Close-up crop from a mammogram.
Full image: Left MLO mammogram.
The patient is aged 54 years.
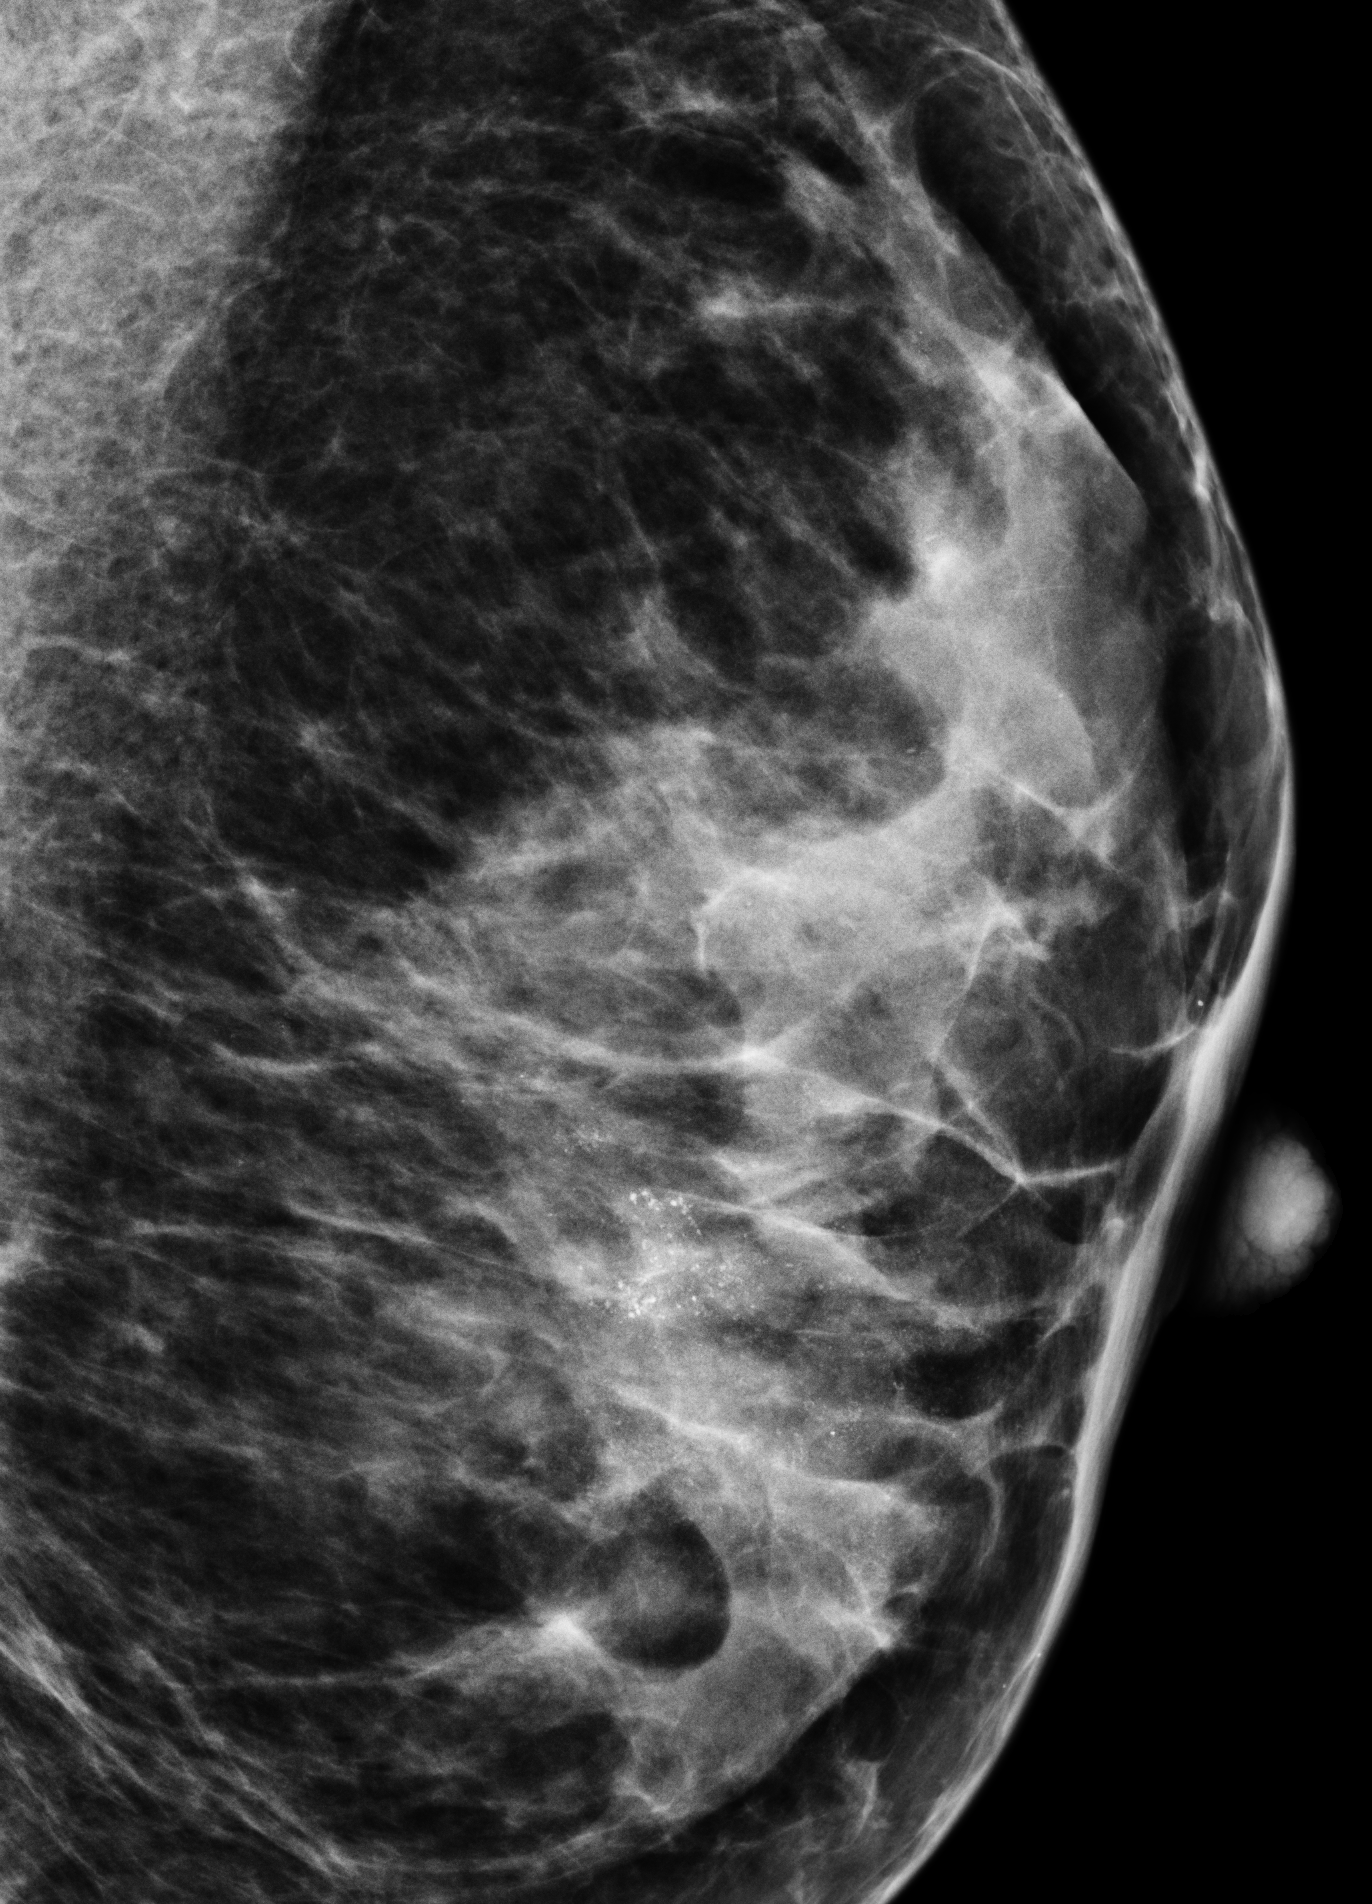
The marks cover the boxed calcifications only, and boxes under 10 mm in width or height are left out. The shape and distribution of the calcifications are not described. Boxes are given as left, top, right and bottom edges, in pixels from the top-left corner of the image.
Marked microcalcifications: {"left": 437, "top": 1073, "right": 980, "bottom": 1620}